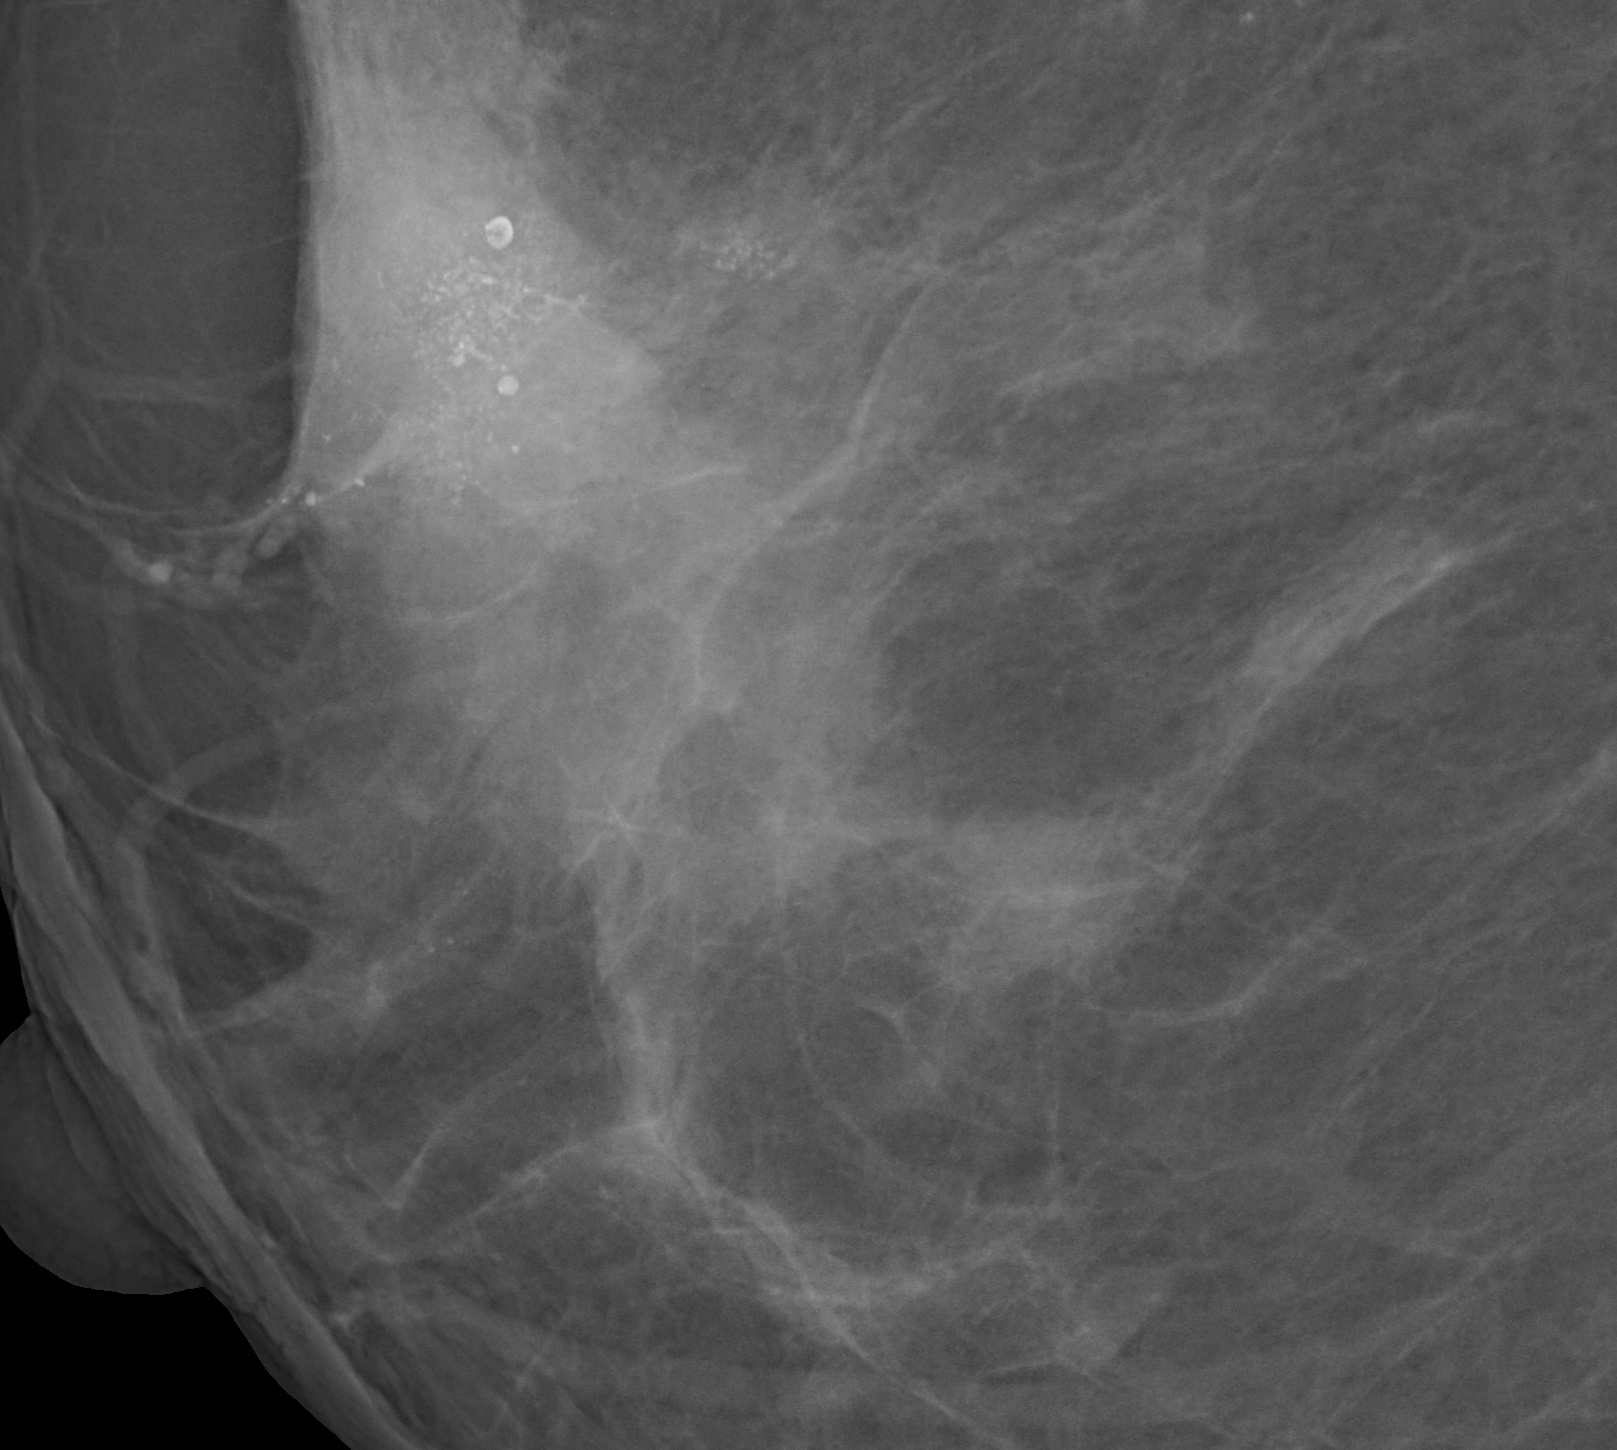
Part of a mammogram, cropped from the full view.
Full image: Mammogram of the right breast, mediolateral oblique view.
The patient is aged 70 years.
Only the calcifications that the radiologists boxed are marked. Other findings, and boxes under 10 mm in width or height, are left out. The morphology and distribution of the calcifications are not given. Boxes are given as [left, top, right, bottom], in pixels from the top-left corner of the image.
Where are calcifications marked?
The radiologists marked calcifications: [228, 217, 833, 565].